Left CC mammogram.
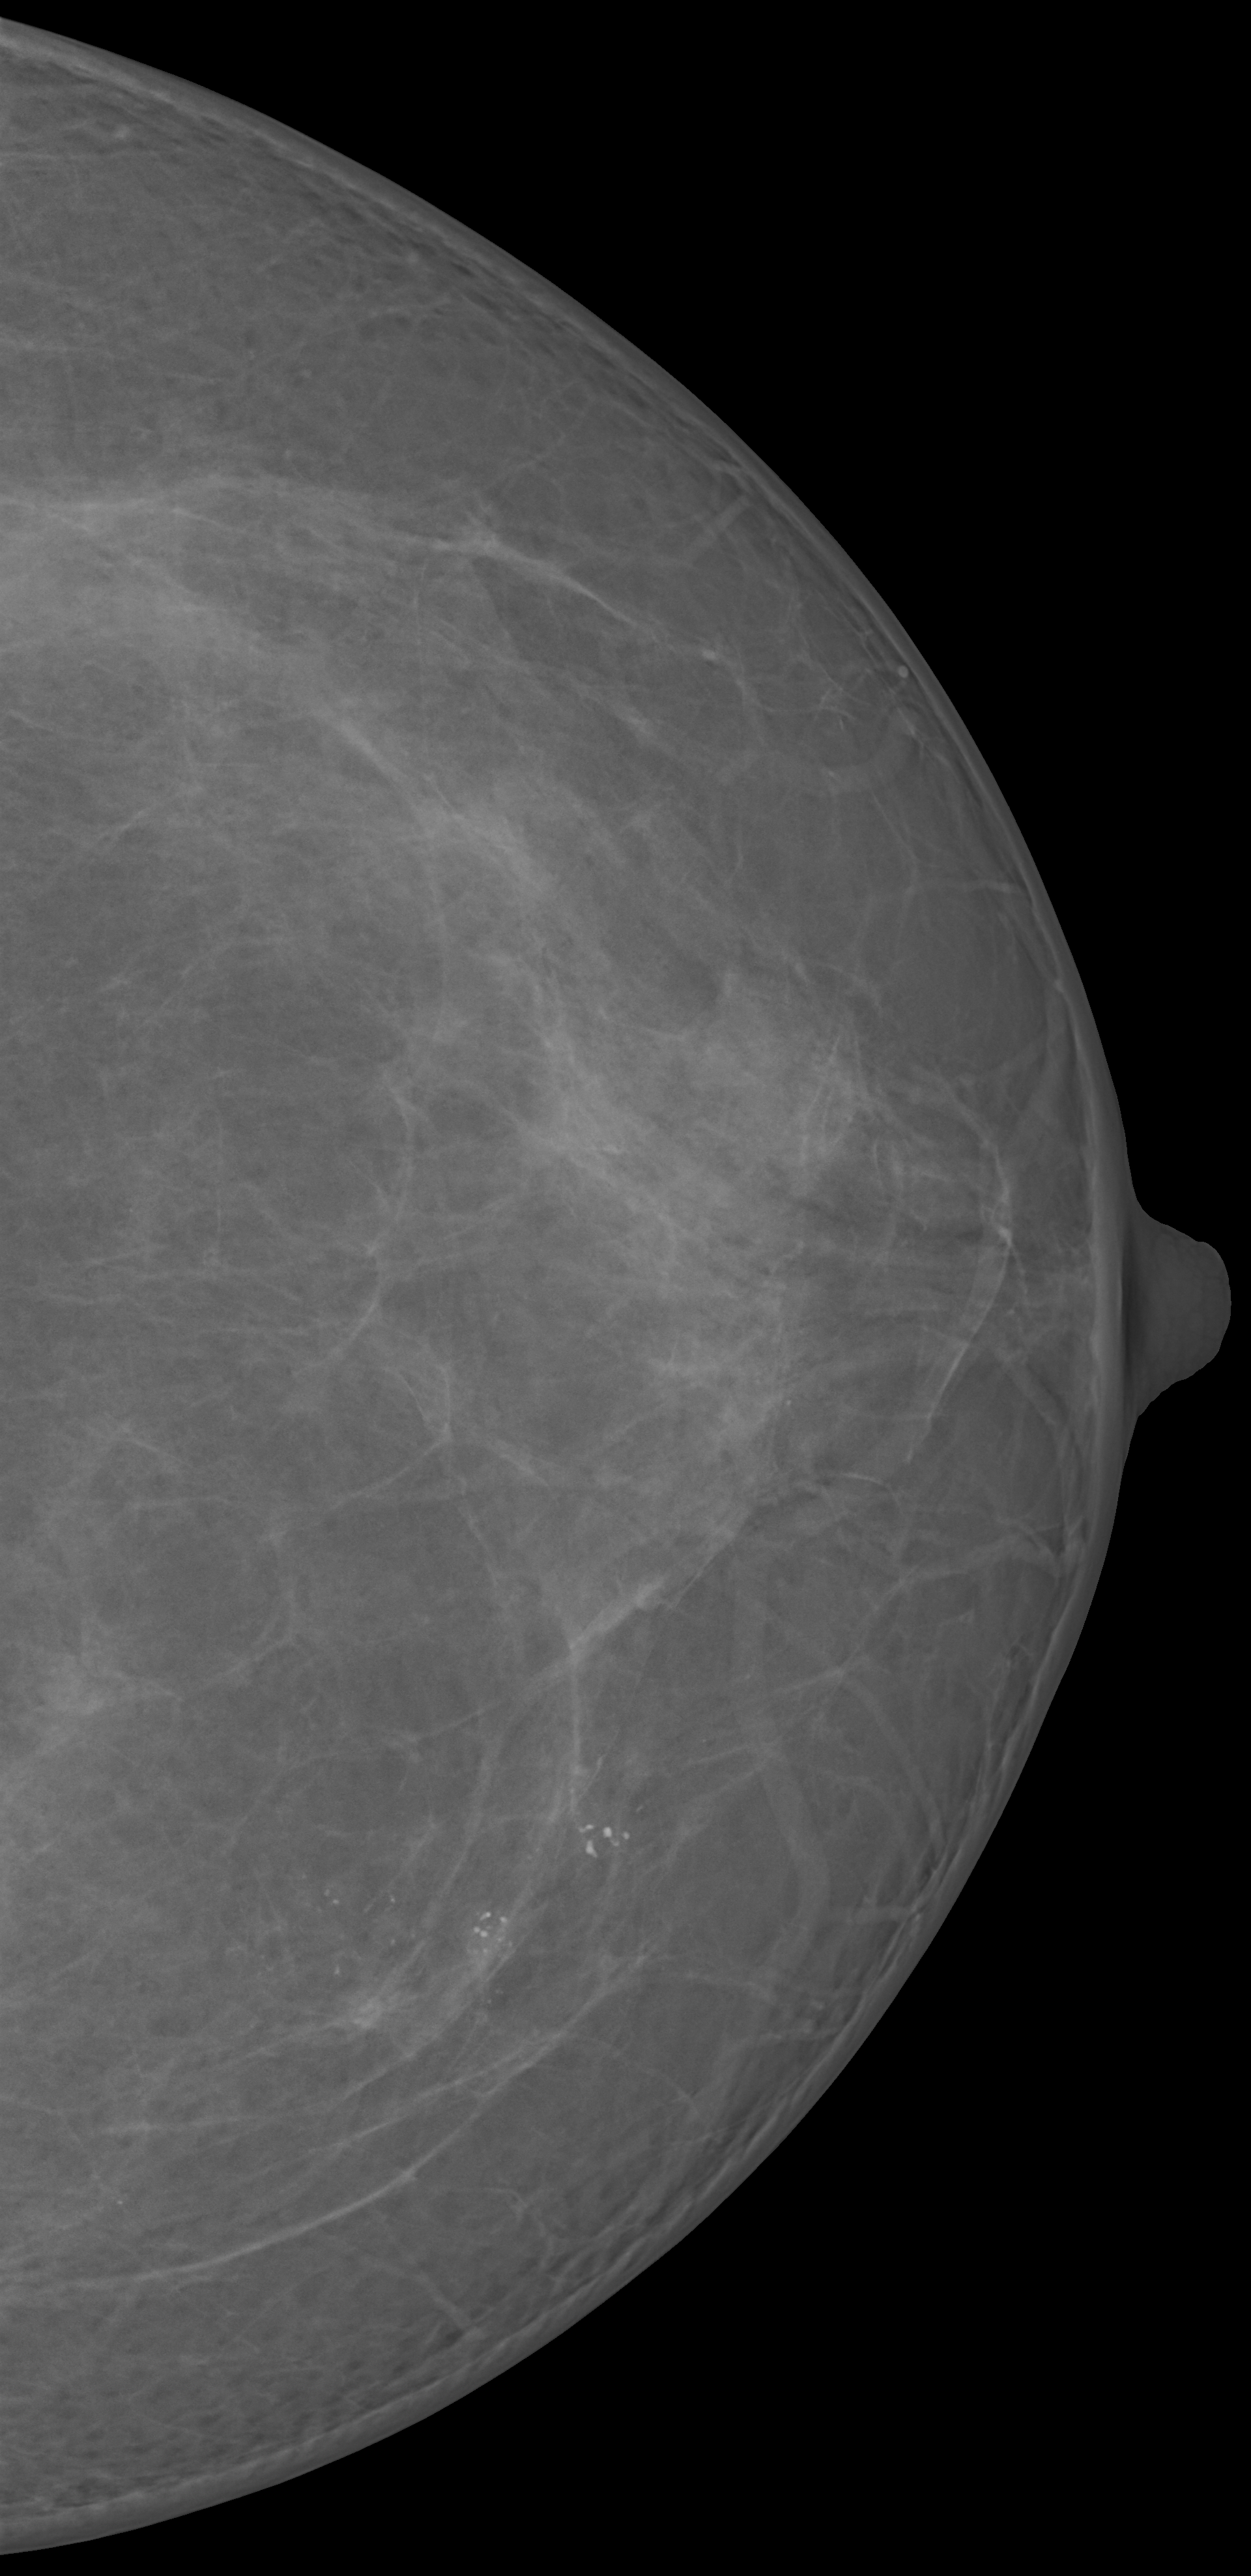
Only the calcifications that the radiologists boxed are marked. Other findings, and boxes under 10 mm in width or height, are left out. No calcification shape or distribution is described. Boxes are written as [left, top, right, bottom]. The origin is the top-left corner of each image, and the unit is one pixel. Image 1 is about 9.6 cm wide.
In image 1, one box marks microcalcifications, at [253, 1811, 660, 2057].
Size of the box: about 31 x 19 mm (width x height).
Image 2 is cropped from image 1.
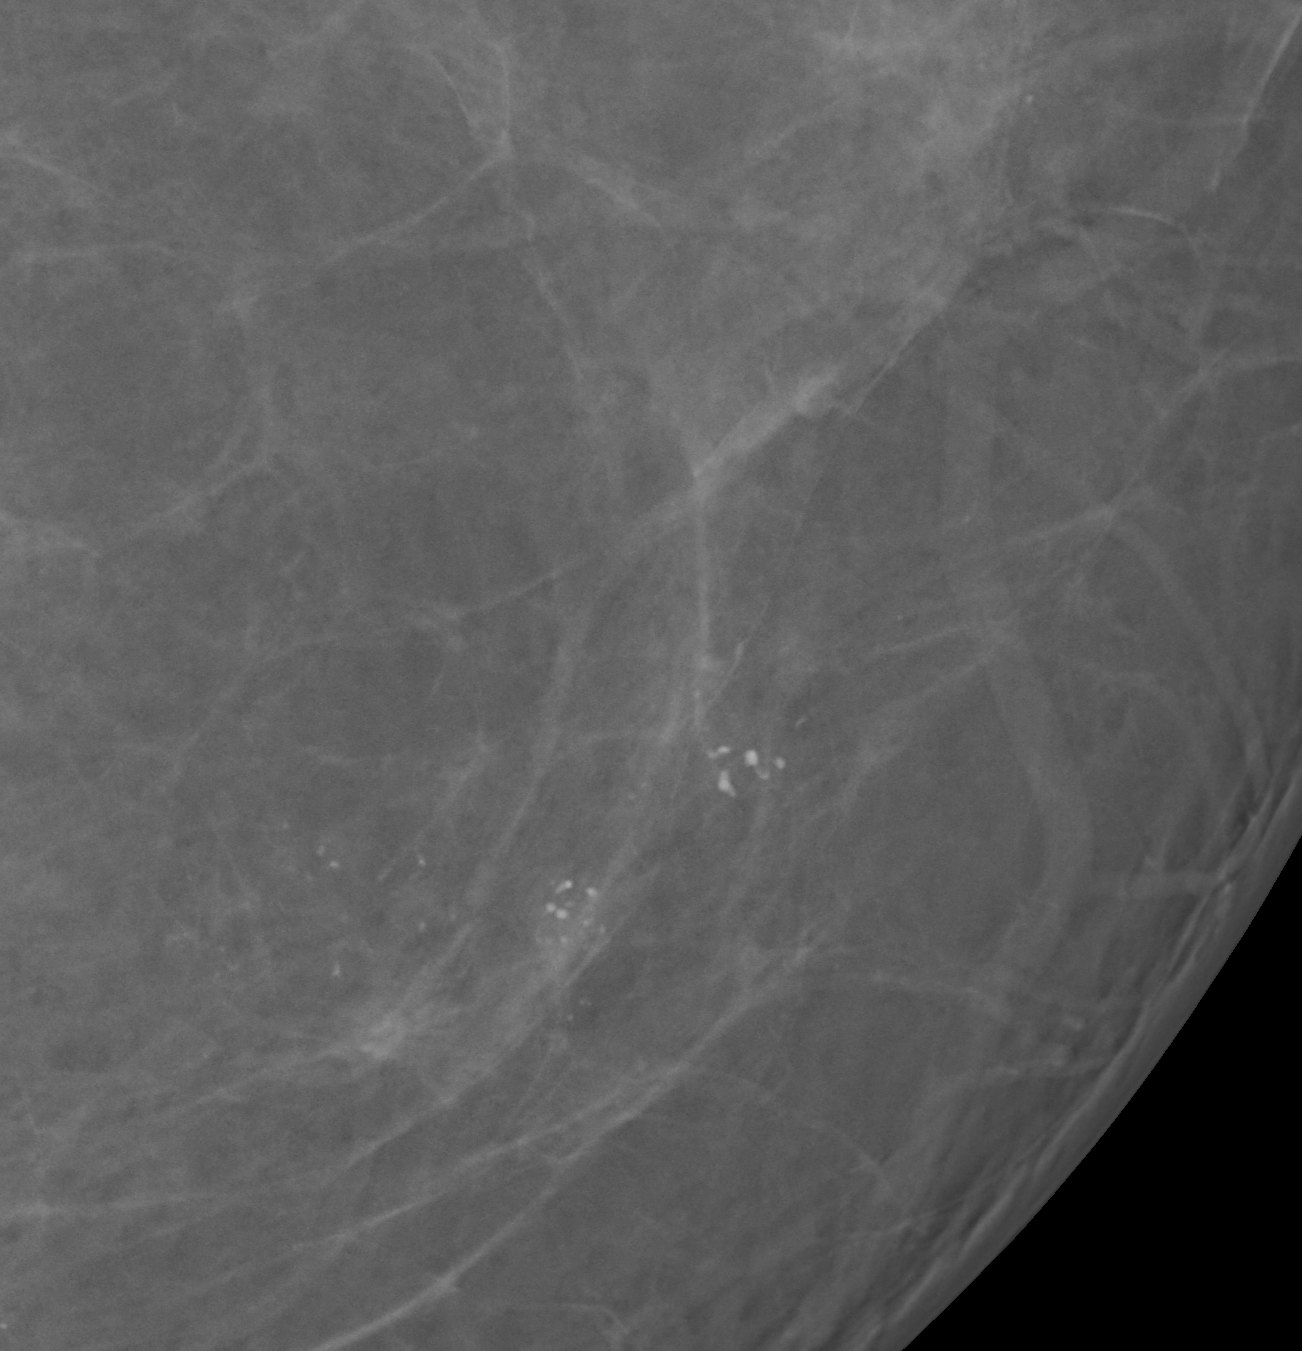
Microcalcifications are marked in image 2 (one box): [208, 726, 832, 1103].